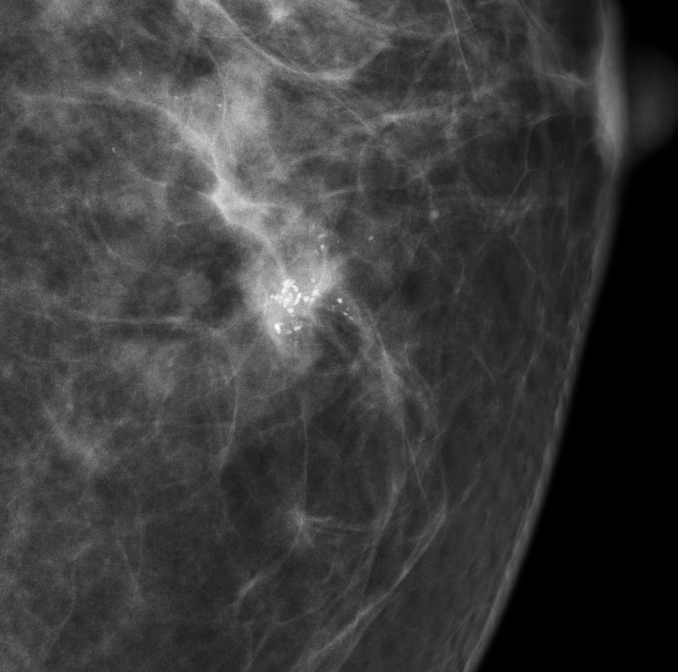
Cropped detail of a digital mammogram.
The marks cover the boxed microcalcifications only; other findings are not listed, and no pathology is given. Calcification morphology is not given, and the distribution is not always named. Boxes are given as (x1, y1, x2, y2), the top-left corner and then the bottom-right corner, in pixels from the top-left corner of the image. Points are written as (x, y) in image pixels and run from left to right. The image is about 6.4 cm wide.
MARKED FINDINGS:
In the image, one box marks a cluster of microcalcifications, at (246, 219, 384, 347).
Size of the box: about 13 x 12 mm (width x height).
Individual microcalcifications marked (22): (275, 297), (277, 327), (283, 291), (285, 283), (287, 300), (288, 332), (290, 295), (290, 310), (295, 287), (296, 328), (297, 300), (299, 295), (306, 299), (312, 299), (313, 280), (315, 291), (320, 236), (322, 246), (339, 300), (345, 313), (351, 318), (370, 238).